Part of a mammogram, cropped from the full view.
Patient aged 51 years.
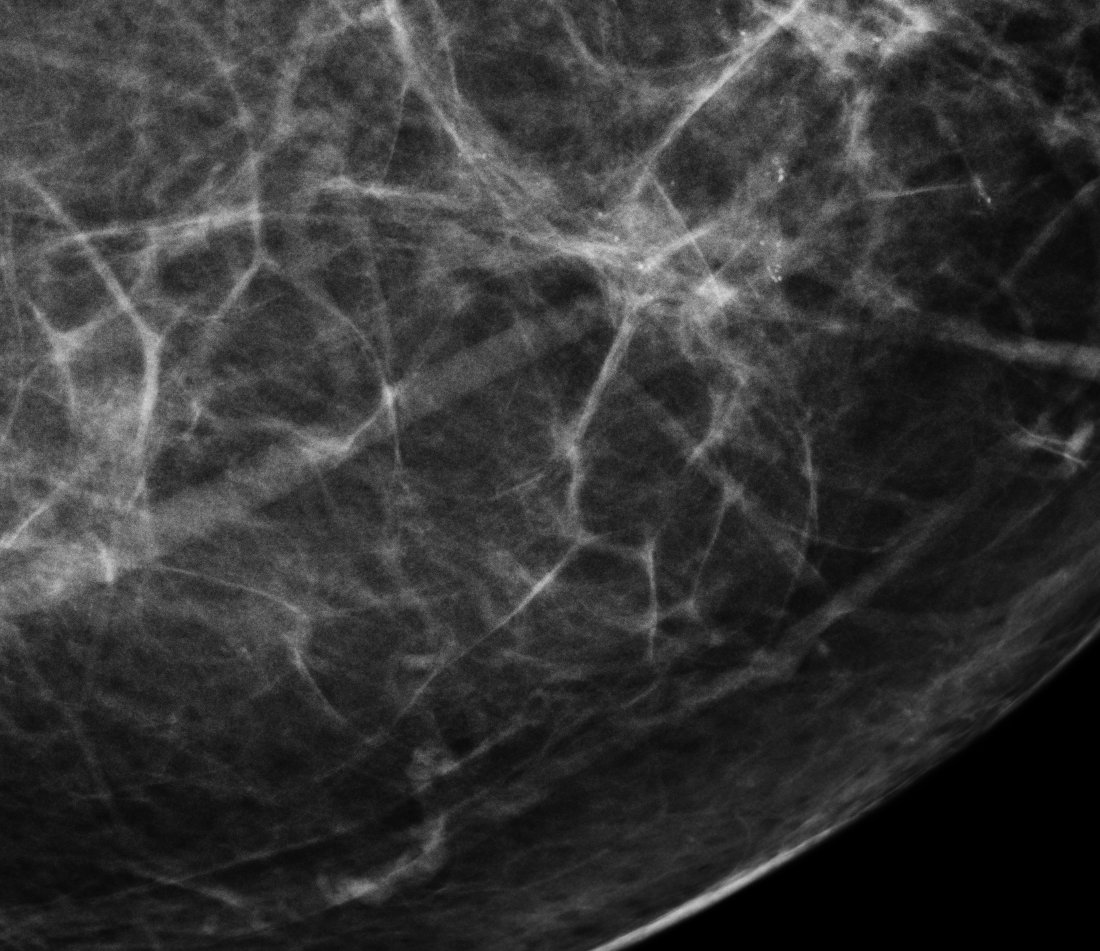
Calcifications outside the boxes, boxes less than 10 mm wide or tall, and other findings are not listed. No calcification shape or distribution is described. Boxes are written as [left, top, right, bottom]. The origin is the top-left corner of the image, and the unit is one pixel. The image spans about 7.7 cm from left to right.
{"finding": "calcifications", "boxes": [[470, 123, 870, 379]], "box_sizes": ["28 x 18 mm"]}